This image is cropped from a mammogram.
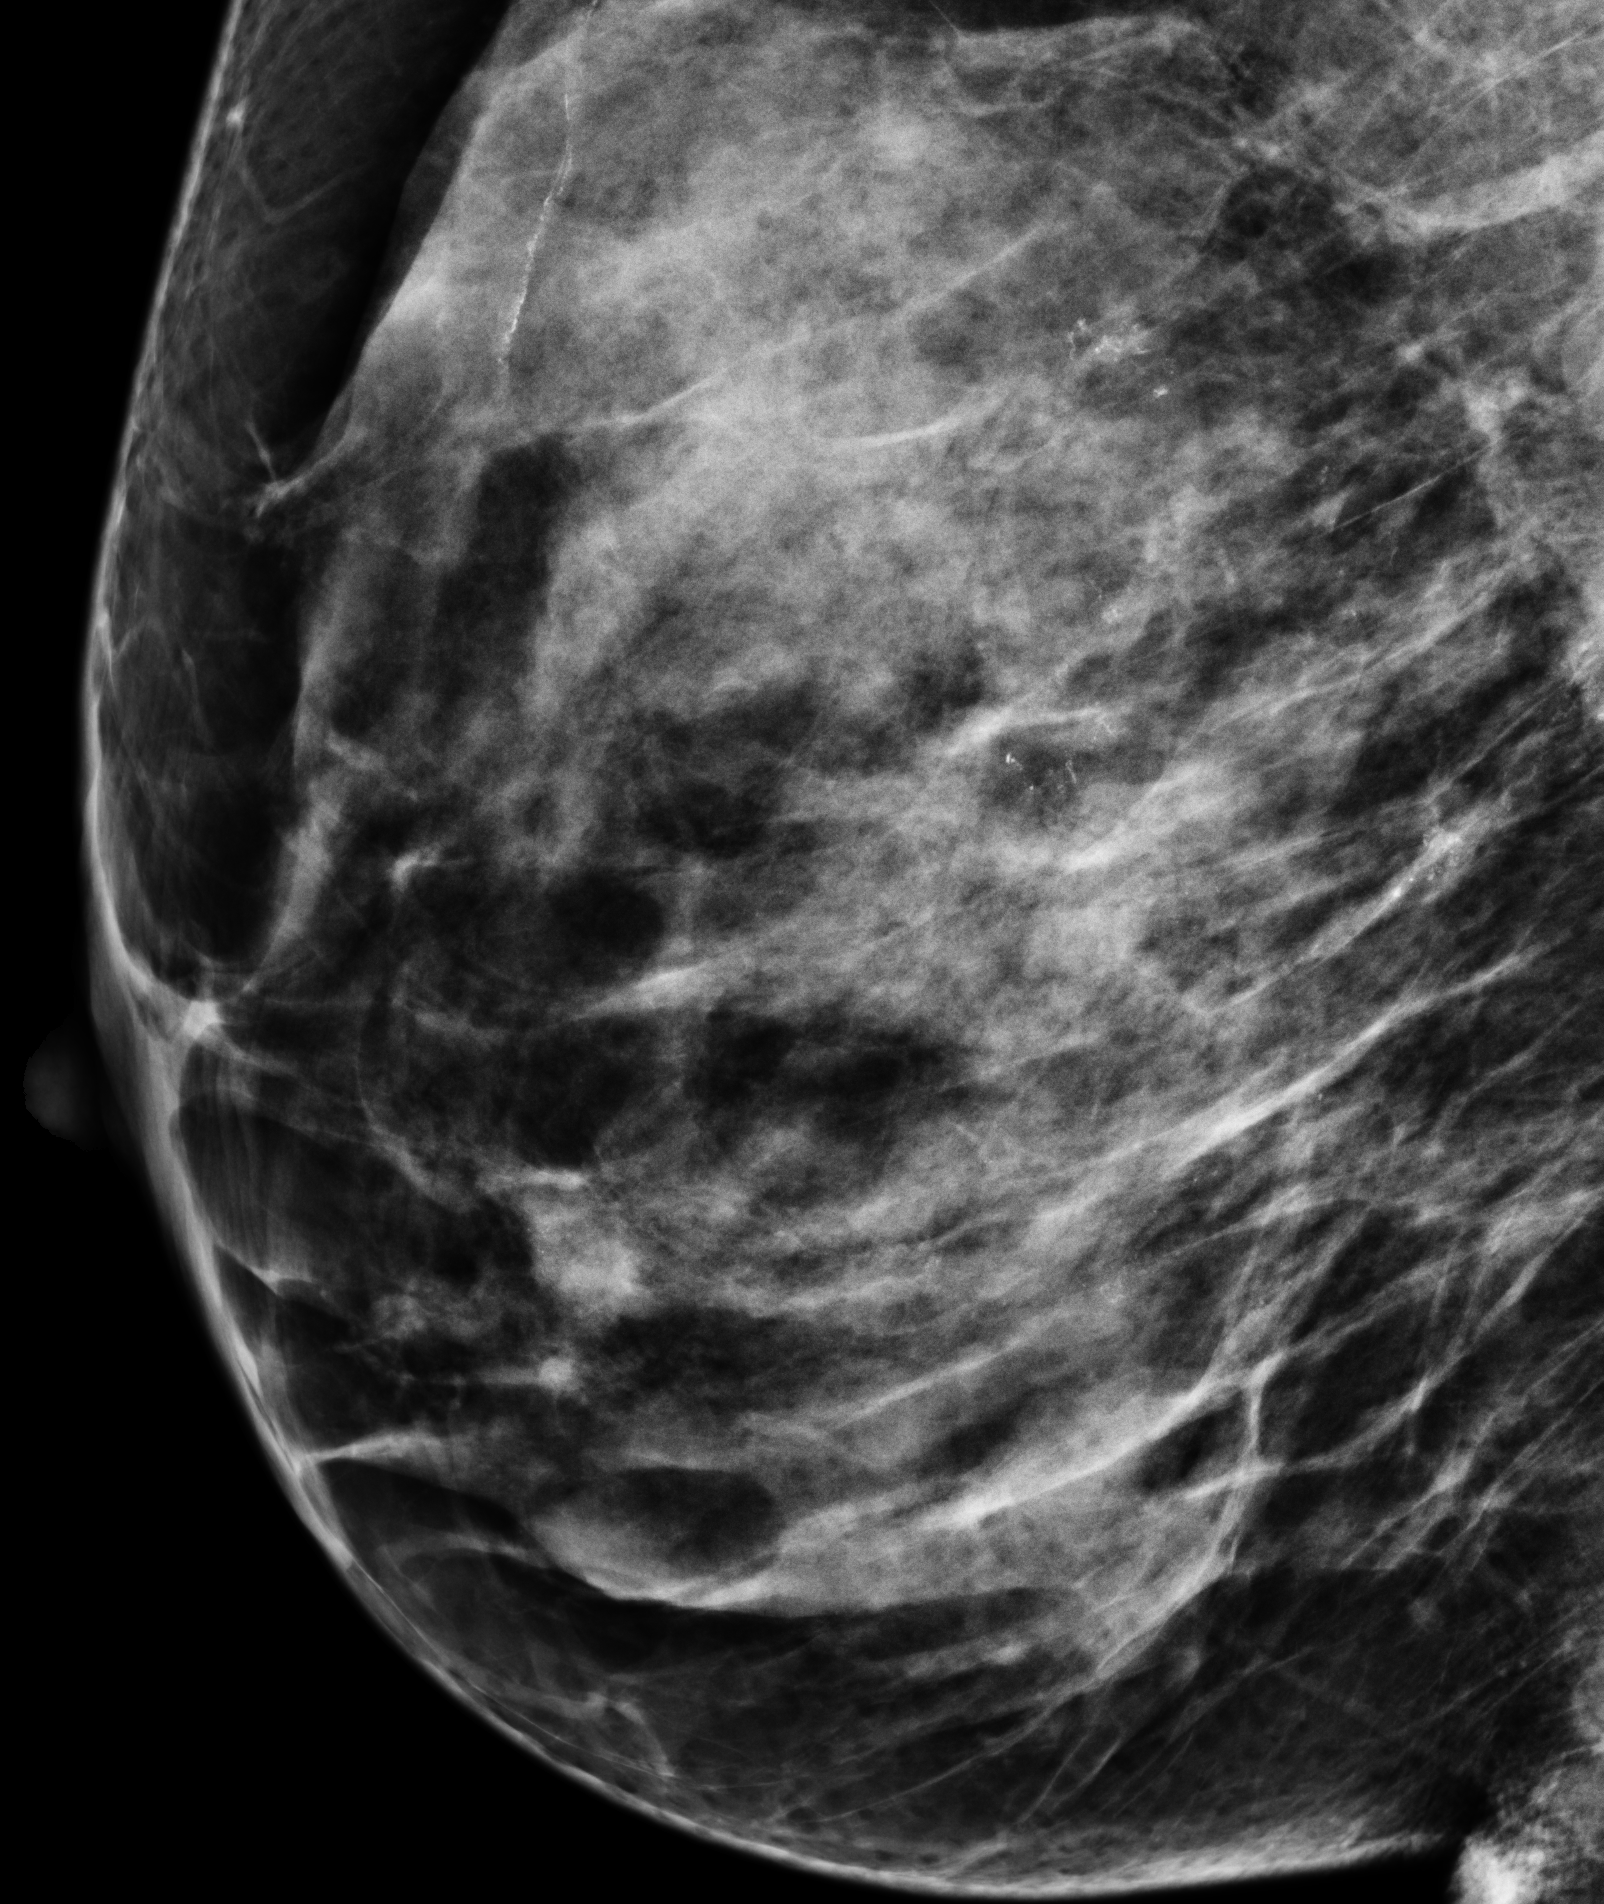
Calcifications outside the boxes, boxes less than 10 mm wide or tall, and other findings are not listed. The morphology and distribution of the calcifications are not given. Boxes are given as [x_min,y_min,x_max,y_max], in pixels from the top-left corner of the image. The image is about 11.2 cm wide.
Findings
Marked: calcifications, at [960,204,1519,969].
Size of the box: about 39 x 54 mm (width x height).